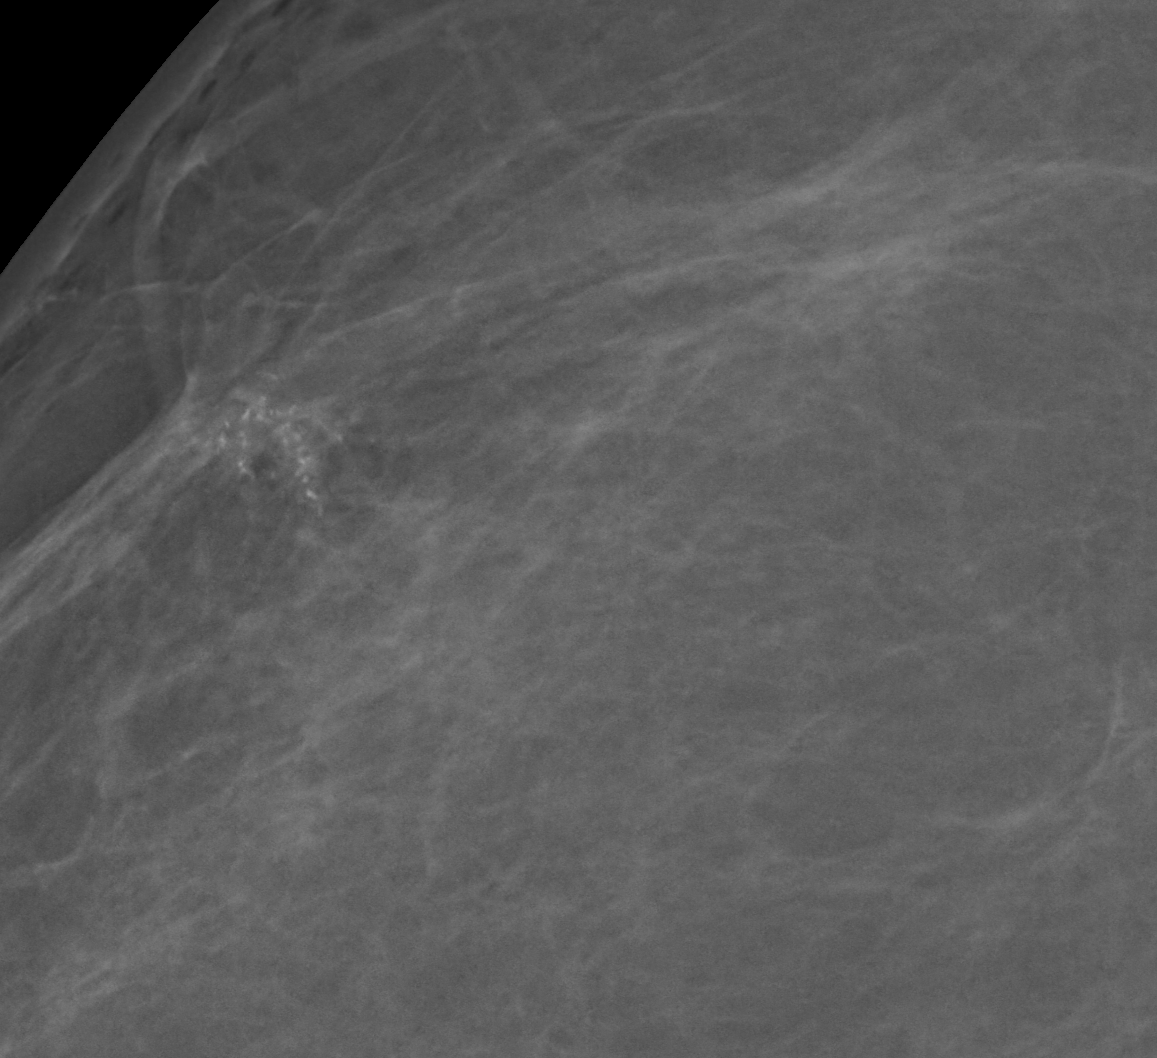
This image is cropped from a mammogram.
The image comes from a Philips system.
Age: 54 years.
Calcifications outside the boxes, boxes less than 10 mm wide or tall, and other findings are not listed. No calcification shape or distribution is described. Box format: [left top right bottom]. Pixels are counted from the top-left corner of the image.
Marked: microcalcifications, at [127 332 387 592].